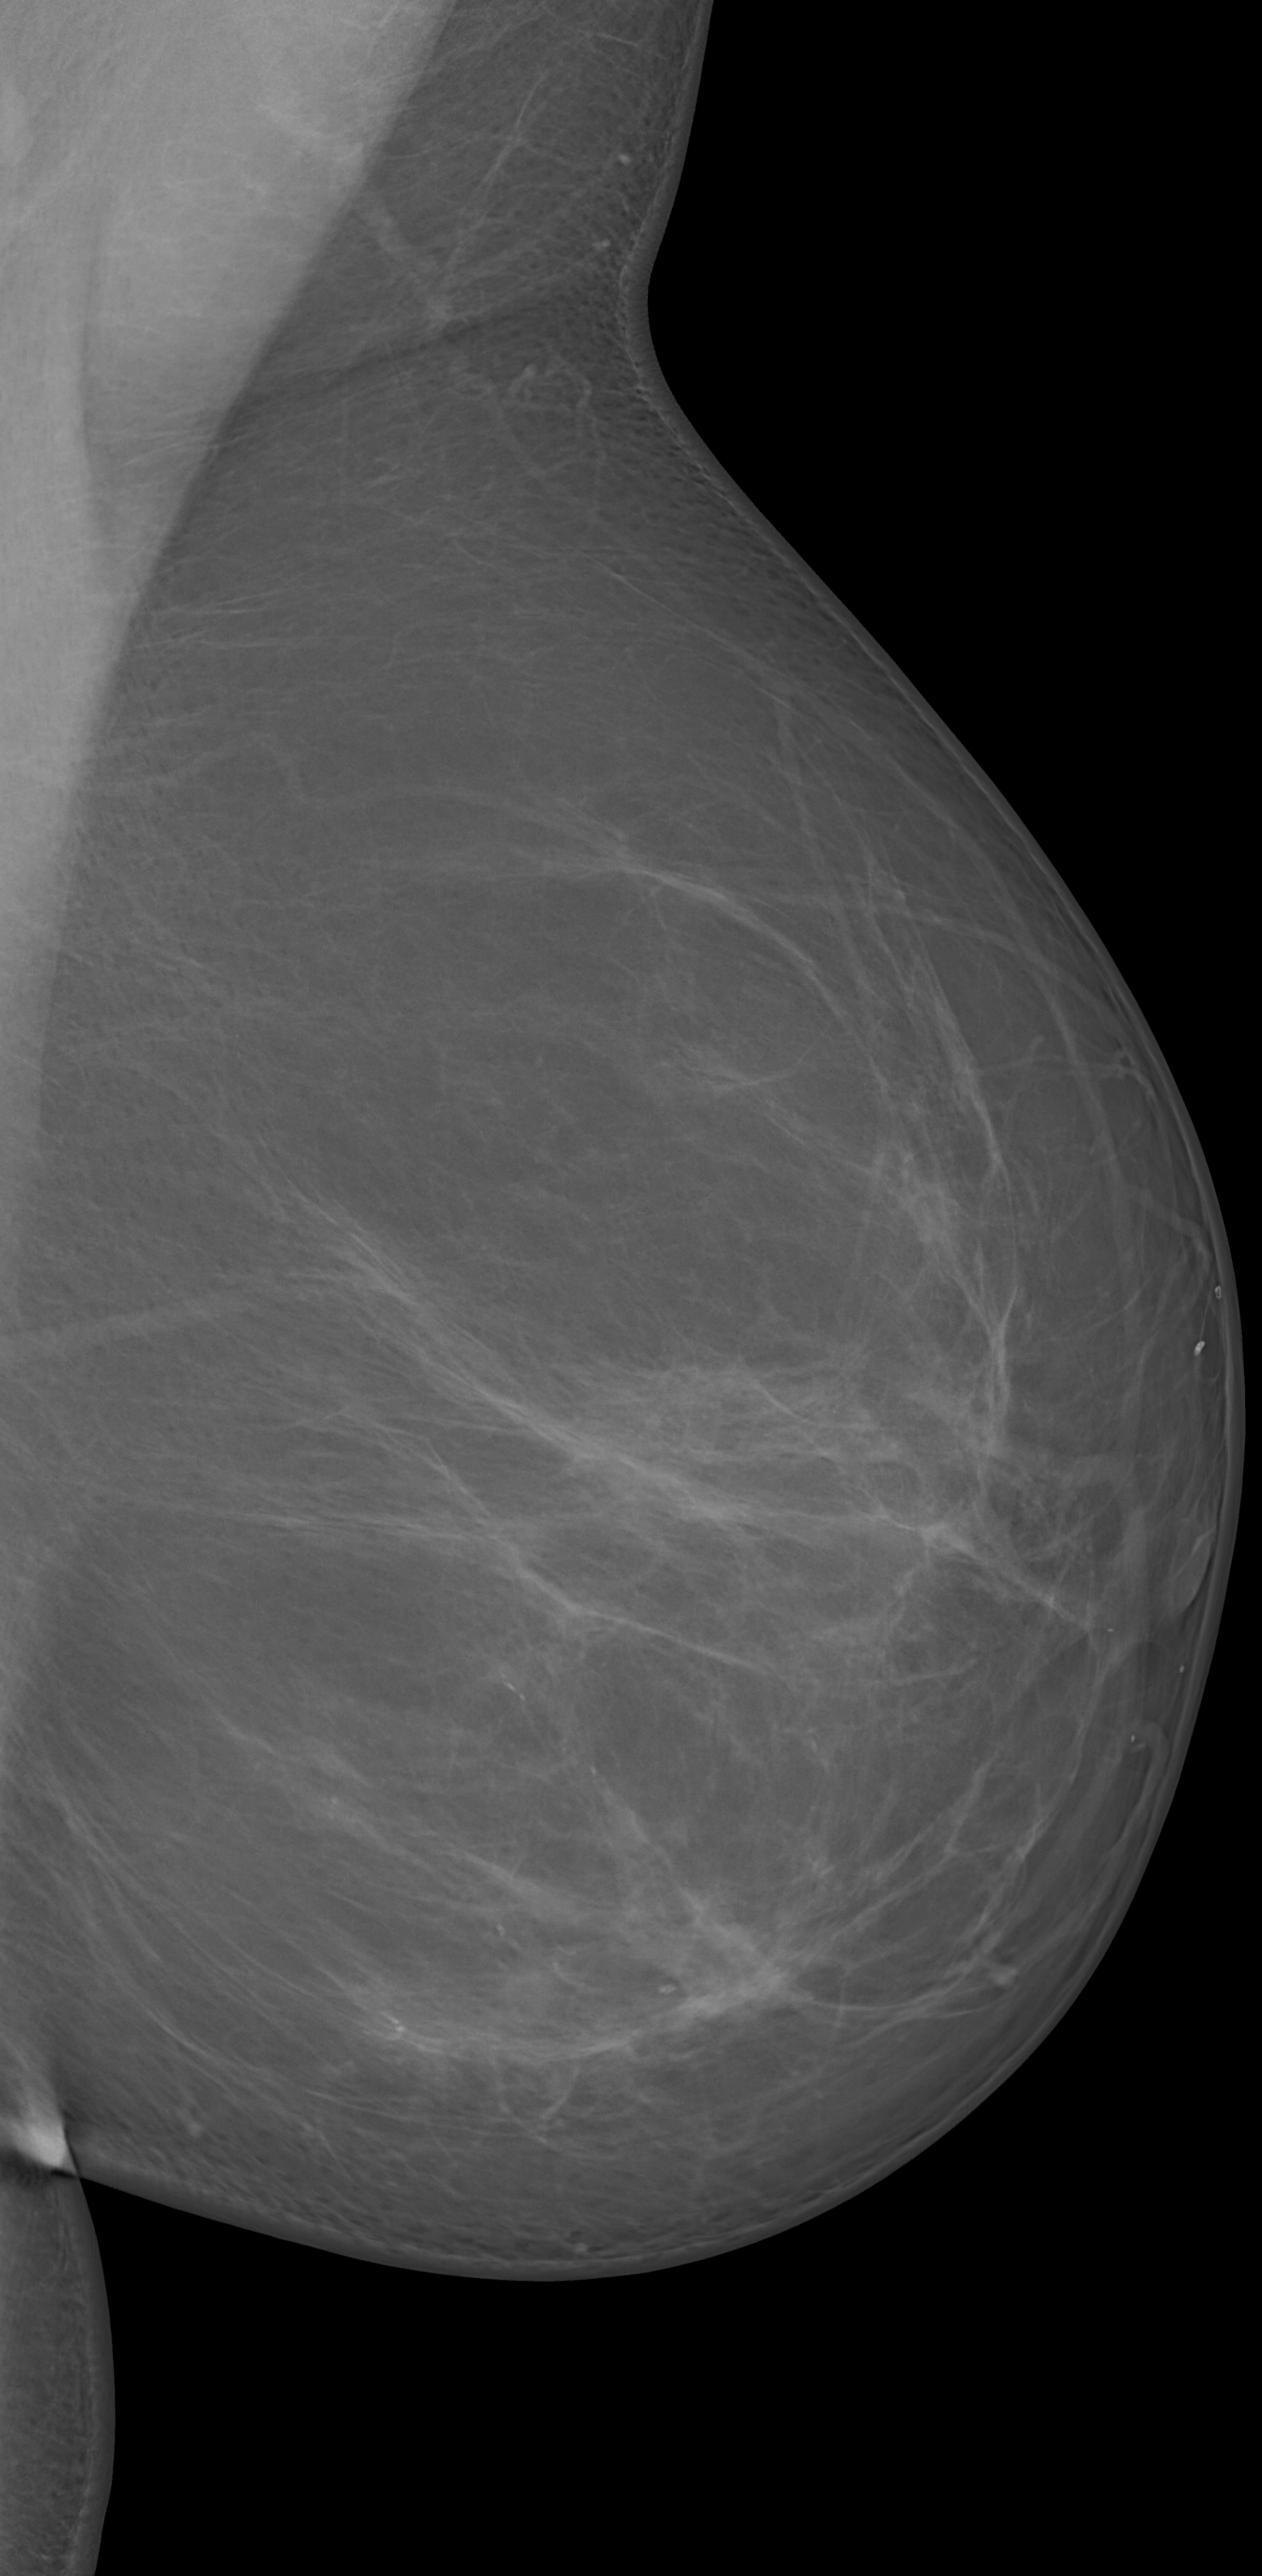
This is the mediolateral oblique (MLO) view of the left breast.
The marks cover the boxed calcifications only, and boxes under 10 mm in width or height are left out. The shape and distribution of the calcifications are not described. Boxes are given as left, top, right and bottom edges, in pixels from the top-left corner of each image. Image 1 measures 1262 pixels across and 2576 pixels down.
{"image": 1, "finding": "microcalcifications", "boxes": [{"left": 337, "top": 1987, "right": 537, "bottom": 2094}]}
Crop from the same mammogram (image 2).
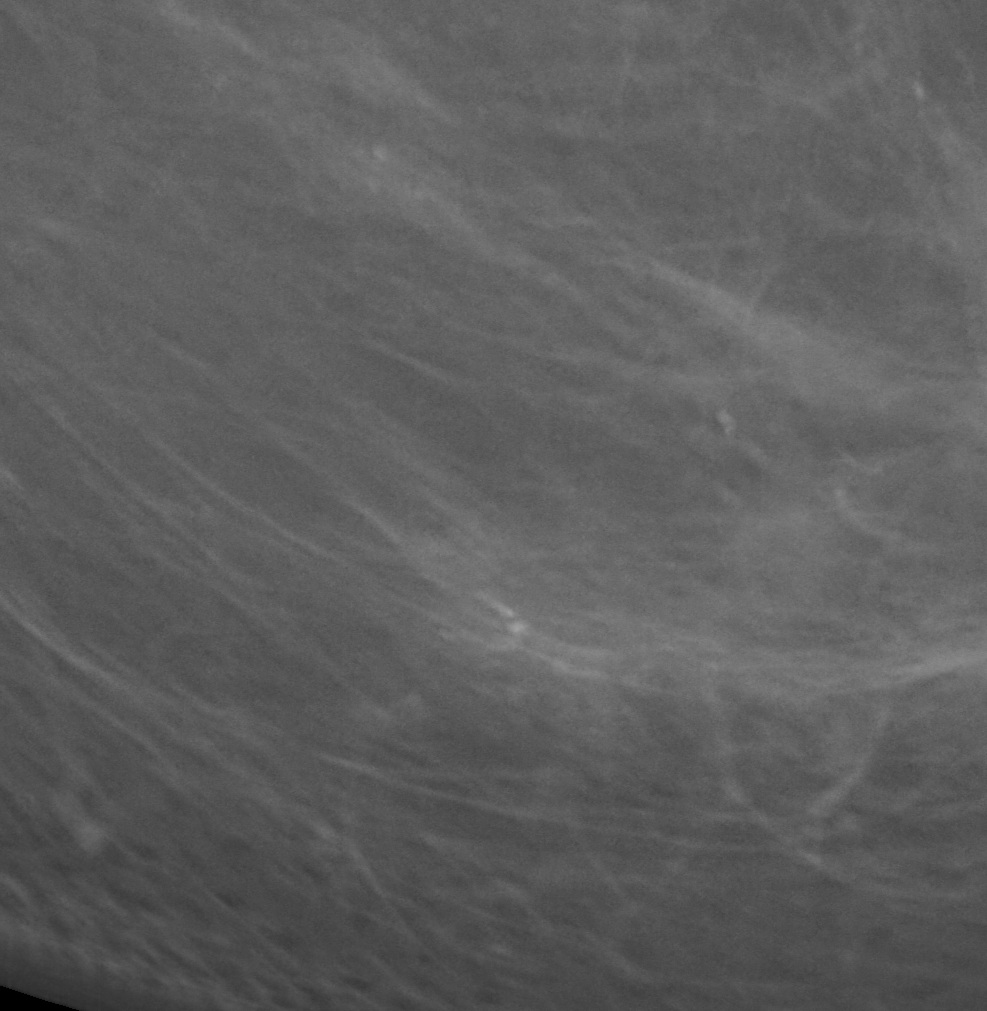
{"image": 2, "finding": "microcalcifications", "boxes": [{"left": 386, "top": 541, "right": 801, "bottom": 764}]}